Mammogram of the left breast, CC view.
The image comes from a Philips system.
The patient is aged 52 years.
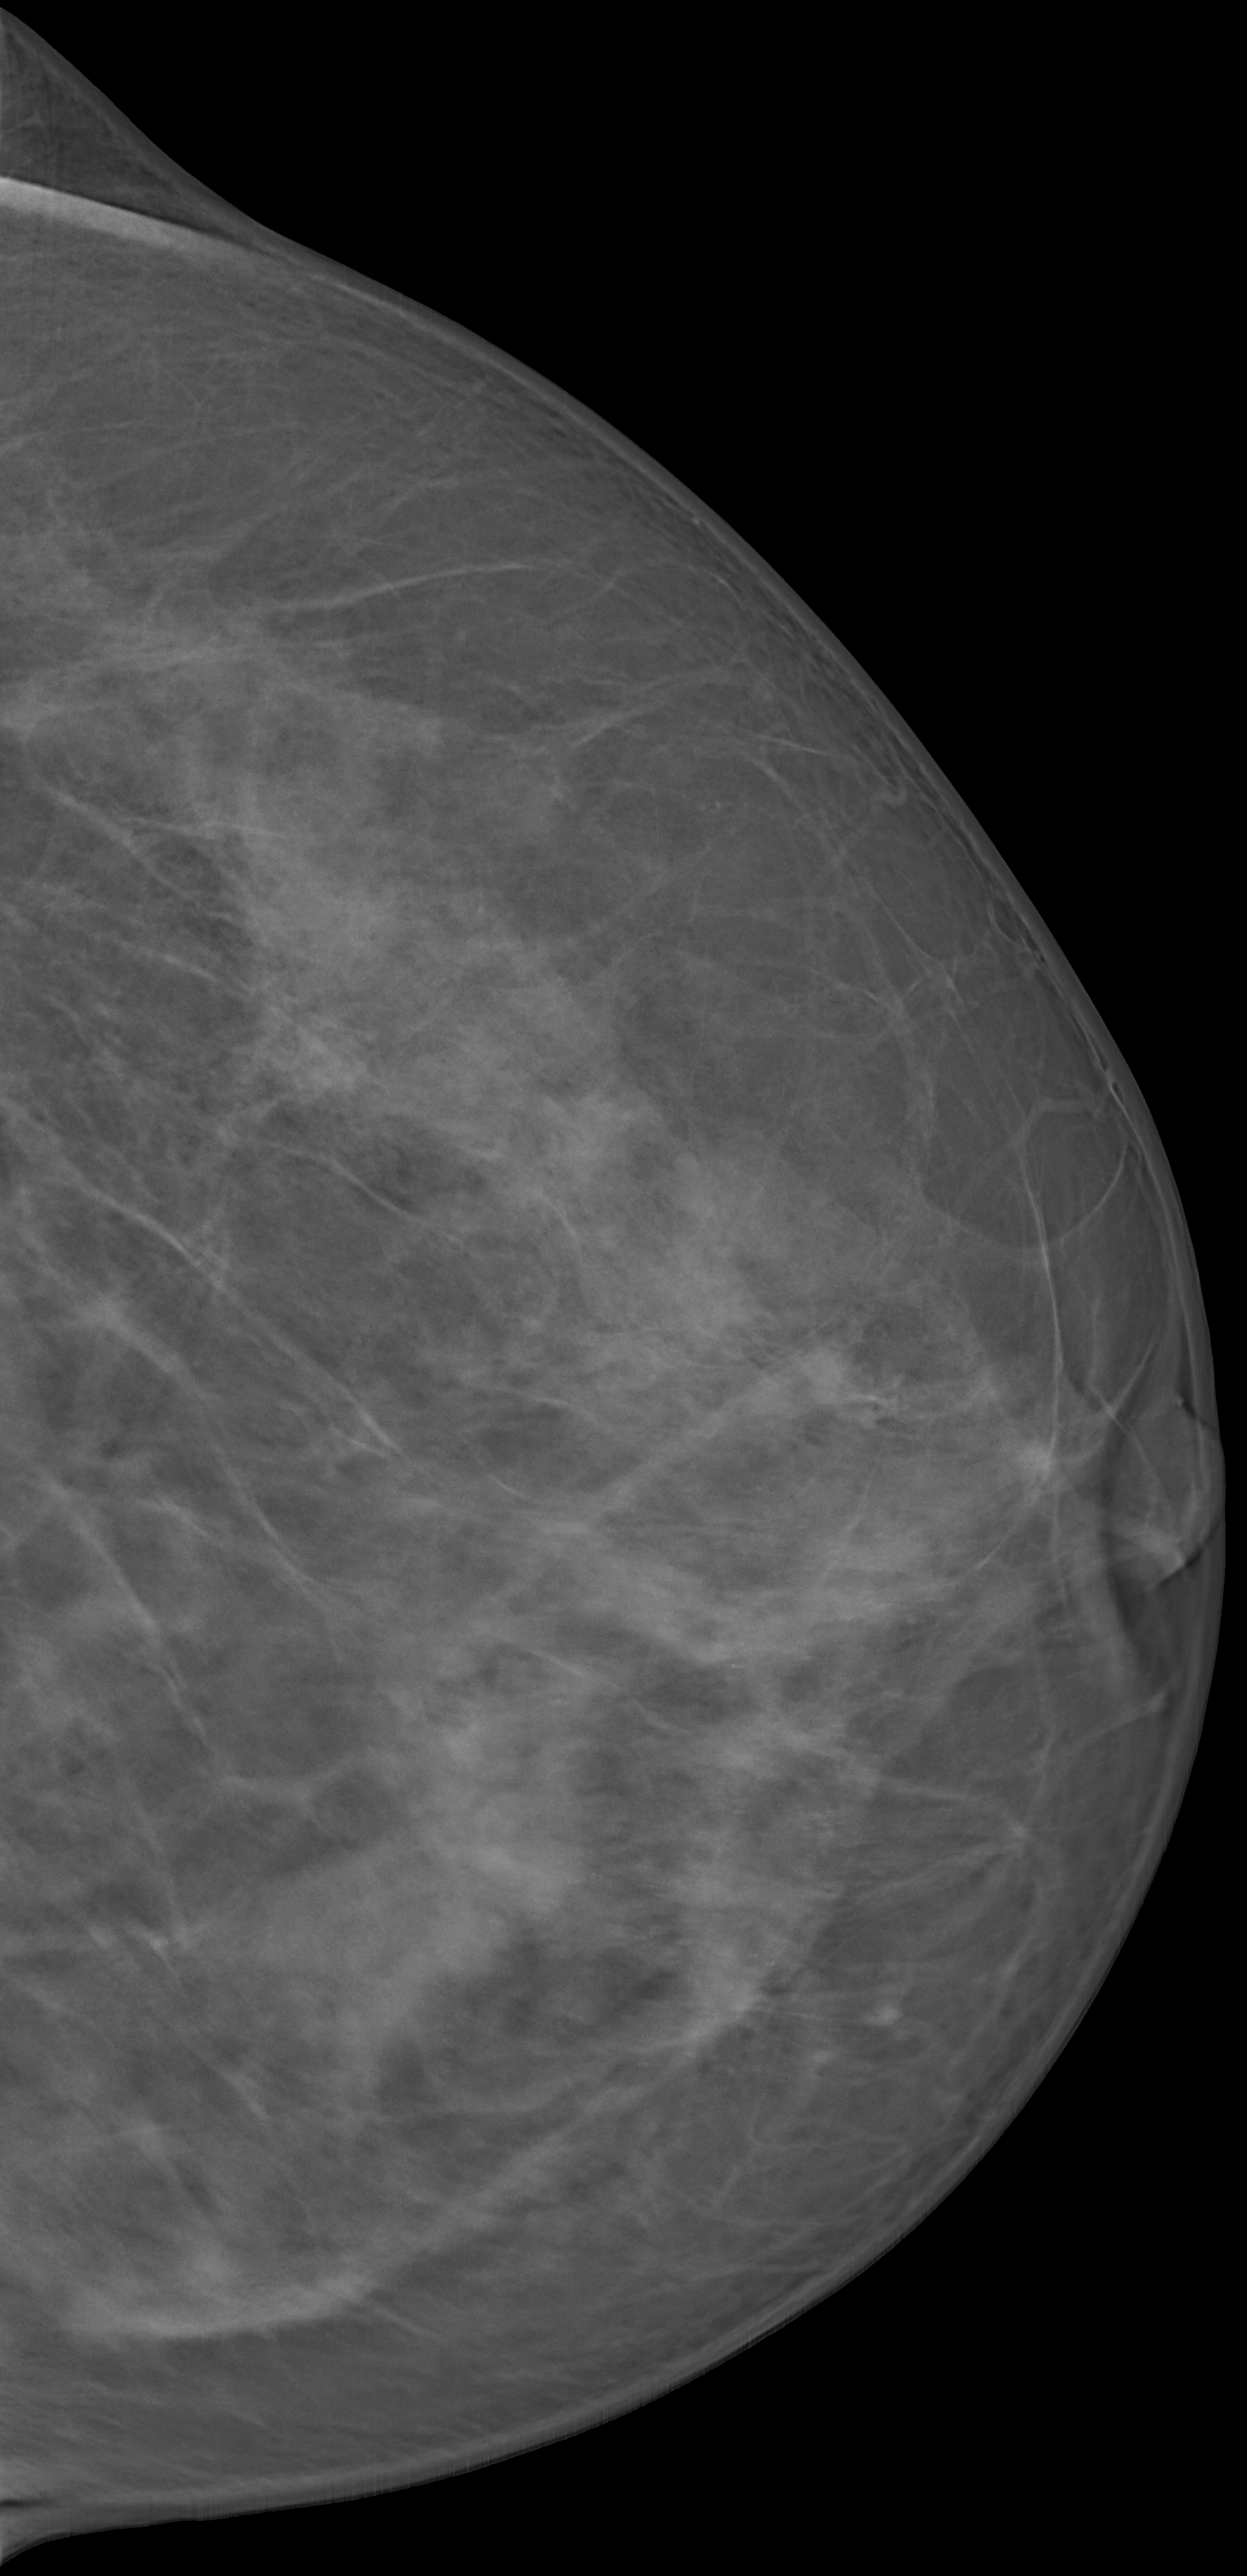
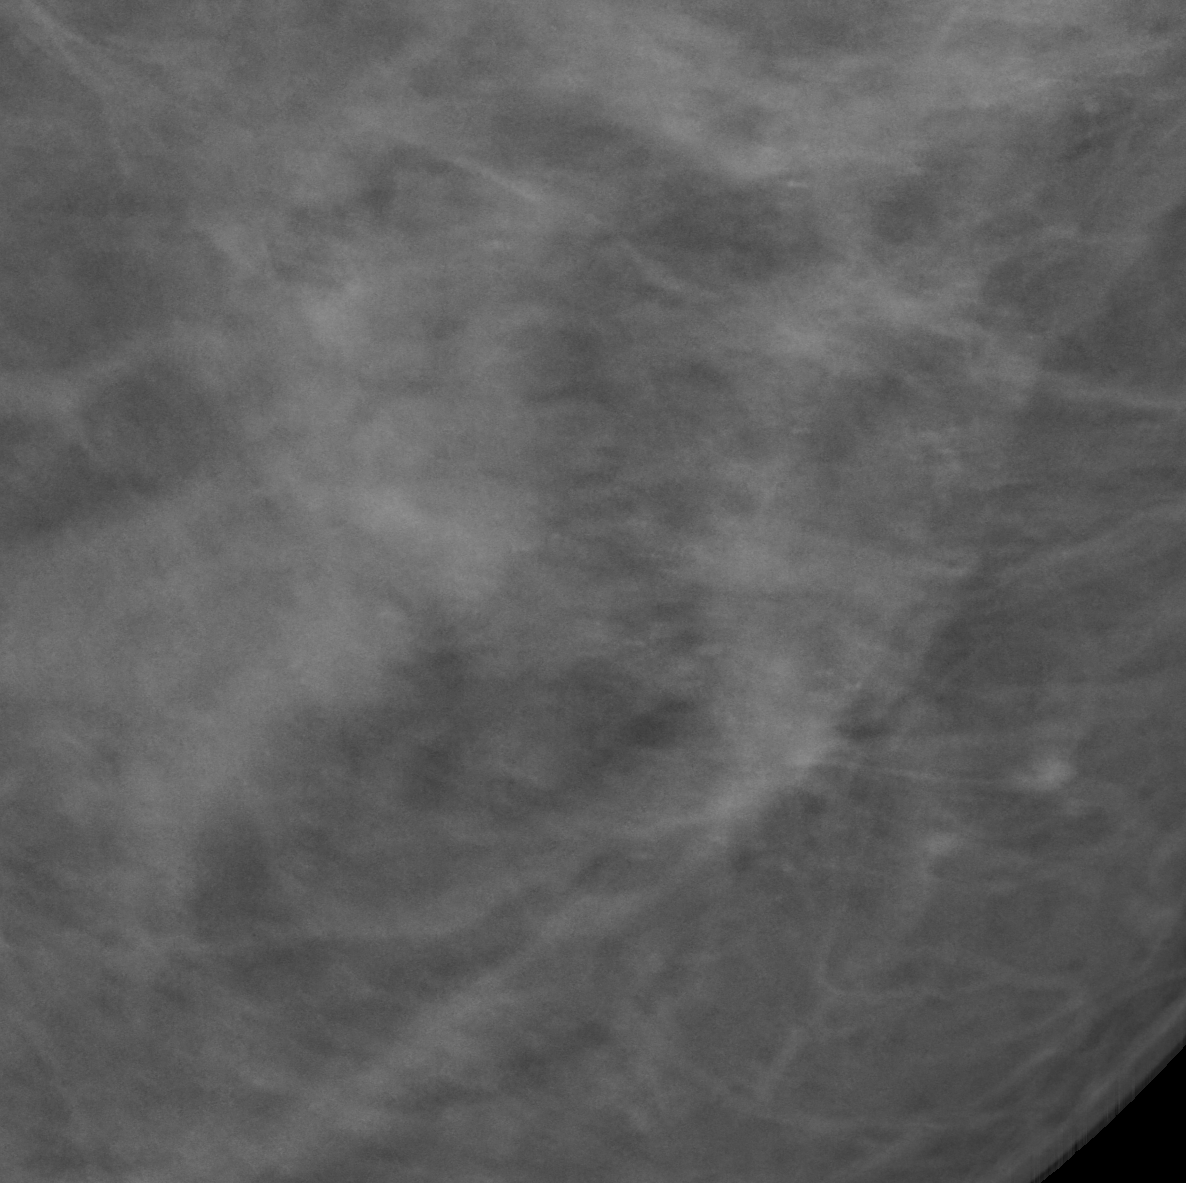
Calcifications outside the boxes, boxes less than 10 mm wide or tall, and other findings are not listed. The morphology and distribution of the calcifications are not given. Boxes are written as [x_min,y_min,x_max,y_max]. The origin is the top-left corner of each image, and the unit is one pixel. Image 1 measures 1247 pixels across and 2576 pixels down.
{"image": 1, "finding": "microcalcifications", "boxes": [[409,1622,840,2064]]}
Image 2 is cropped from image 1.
{"image": 2, "finding": "microcalcifications", "boxes": [[244,110,972,856]]}